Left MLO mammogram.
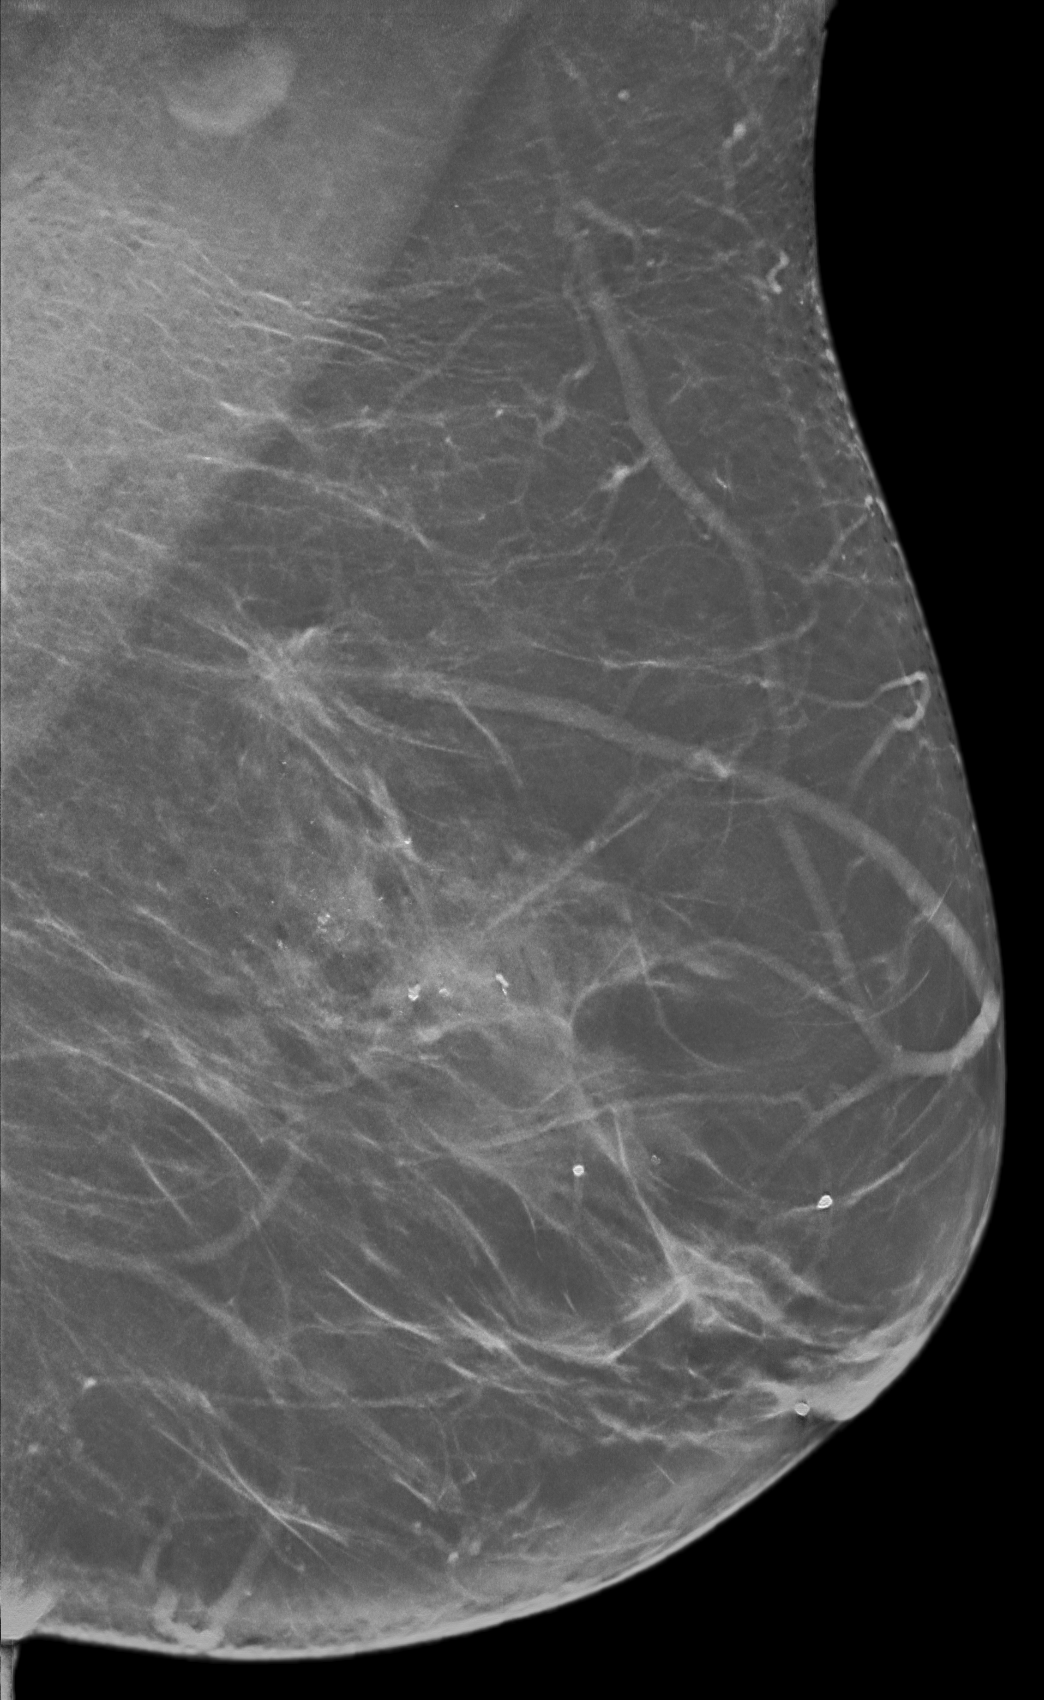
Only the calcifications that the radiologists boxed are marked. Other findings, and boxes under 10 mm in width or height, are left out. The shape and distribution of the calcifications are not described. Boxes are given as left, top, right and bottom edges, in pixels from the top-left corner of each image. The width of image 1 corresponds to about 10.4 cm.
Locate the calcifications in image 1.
In image 1, one box marks calcifications, at {"left": 243, "top": 784, "right": 584, "bottom": 1095}.
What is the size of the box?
The box measures about 34 x 31 mm (width x height).
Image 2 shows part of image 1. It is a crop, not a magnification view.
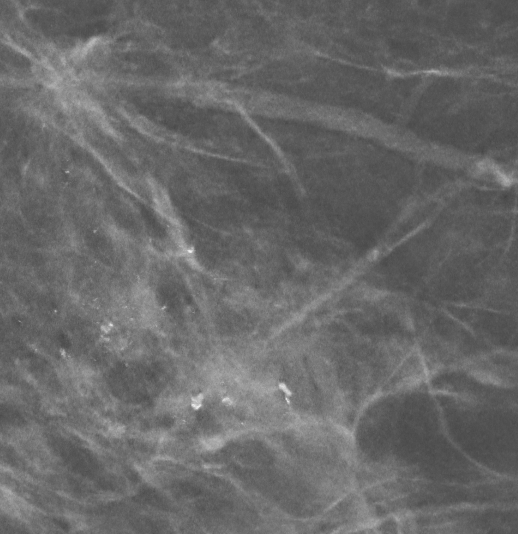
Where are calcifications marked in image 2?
The marked calcifications lie within {"left": 26, "top": 193, "right": 367, "bottom": 504} in image 2.